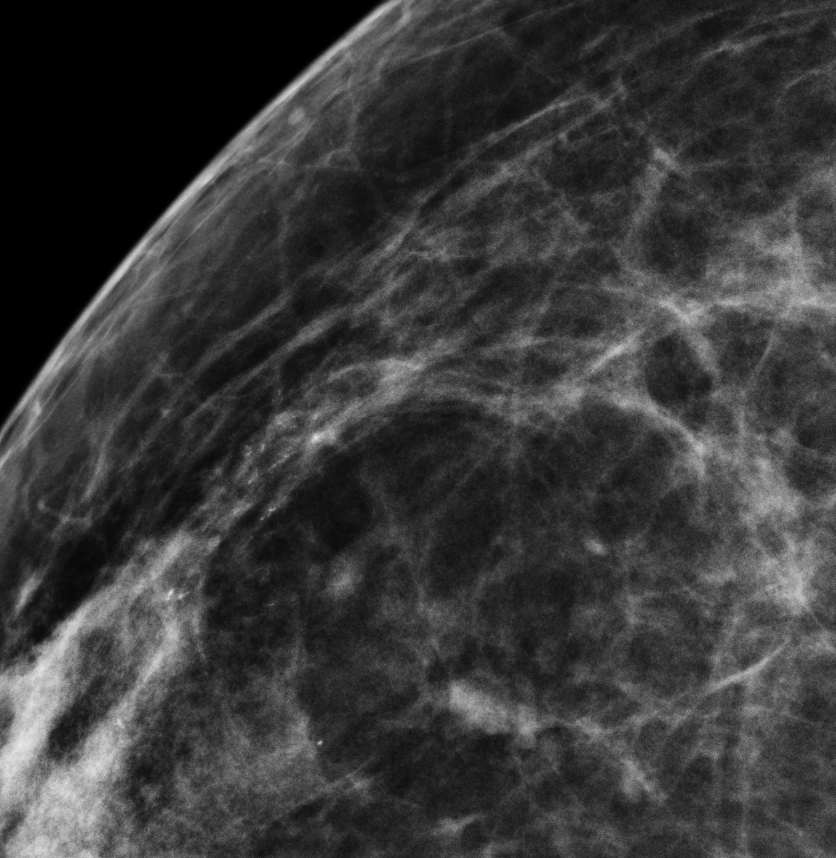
Close-up crop from a mammogram.
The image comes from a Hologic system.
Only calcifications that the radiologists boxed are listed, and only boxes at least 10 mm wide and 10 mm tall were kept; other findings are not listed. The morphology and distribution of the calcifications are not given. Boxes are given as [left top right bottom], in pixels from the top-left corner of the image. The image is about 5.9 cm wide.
In the image, one box marks calcifications, at [117 394 352 665].
Size of the box: about 16 x 19 mm (width x height).